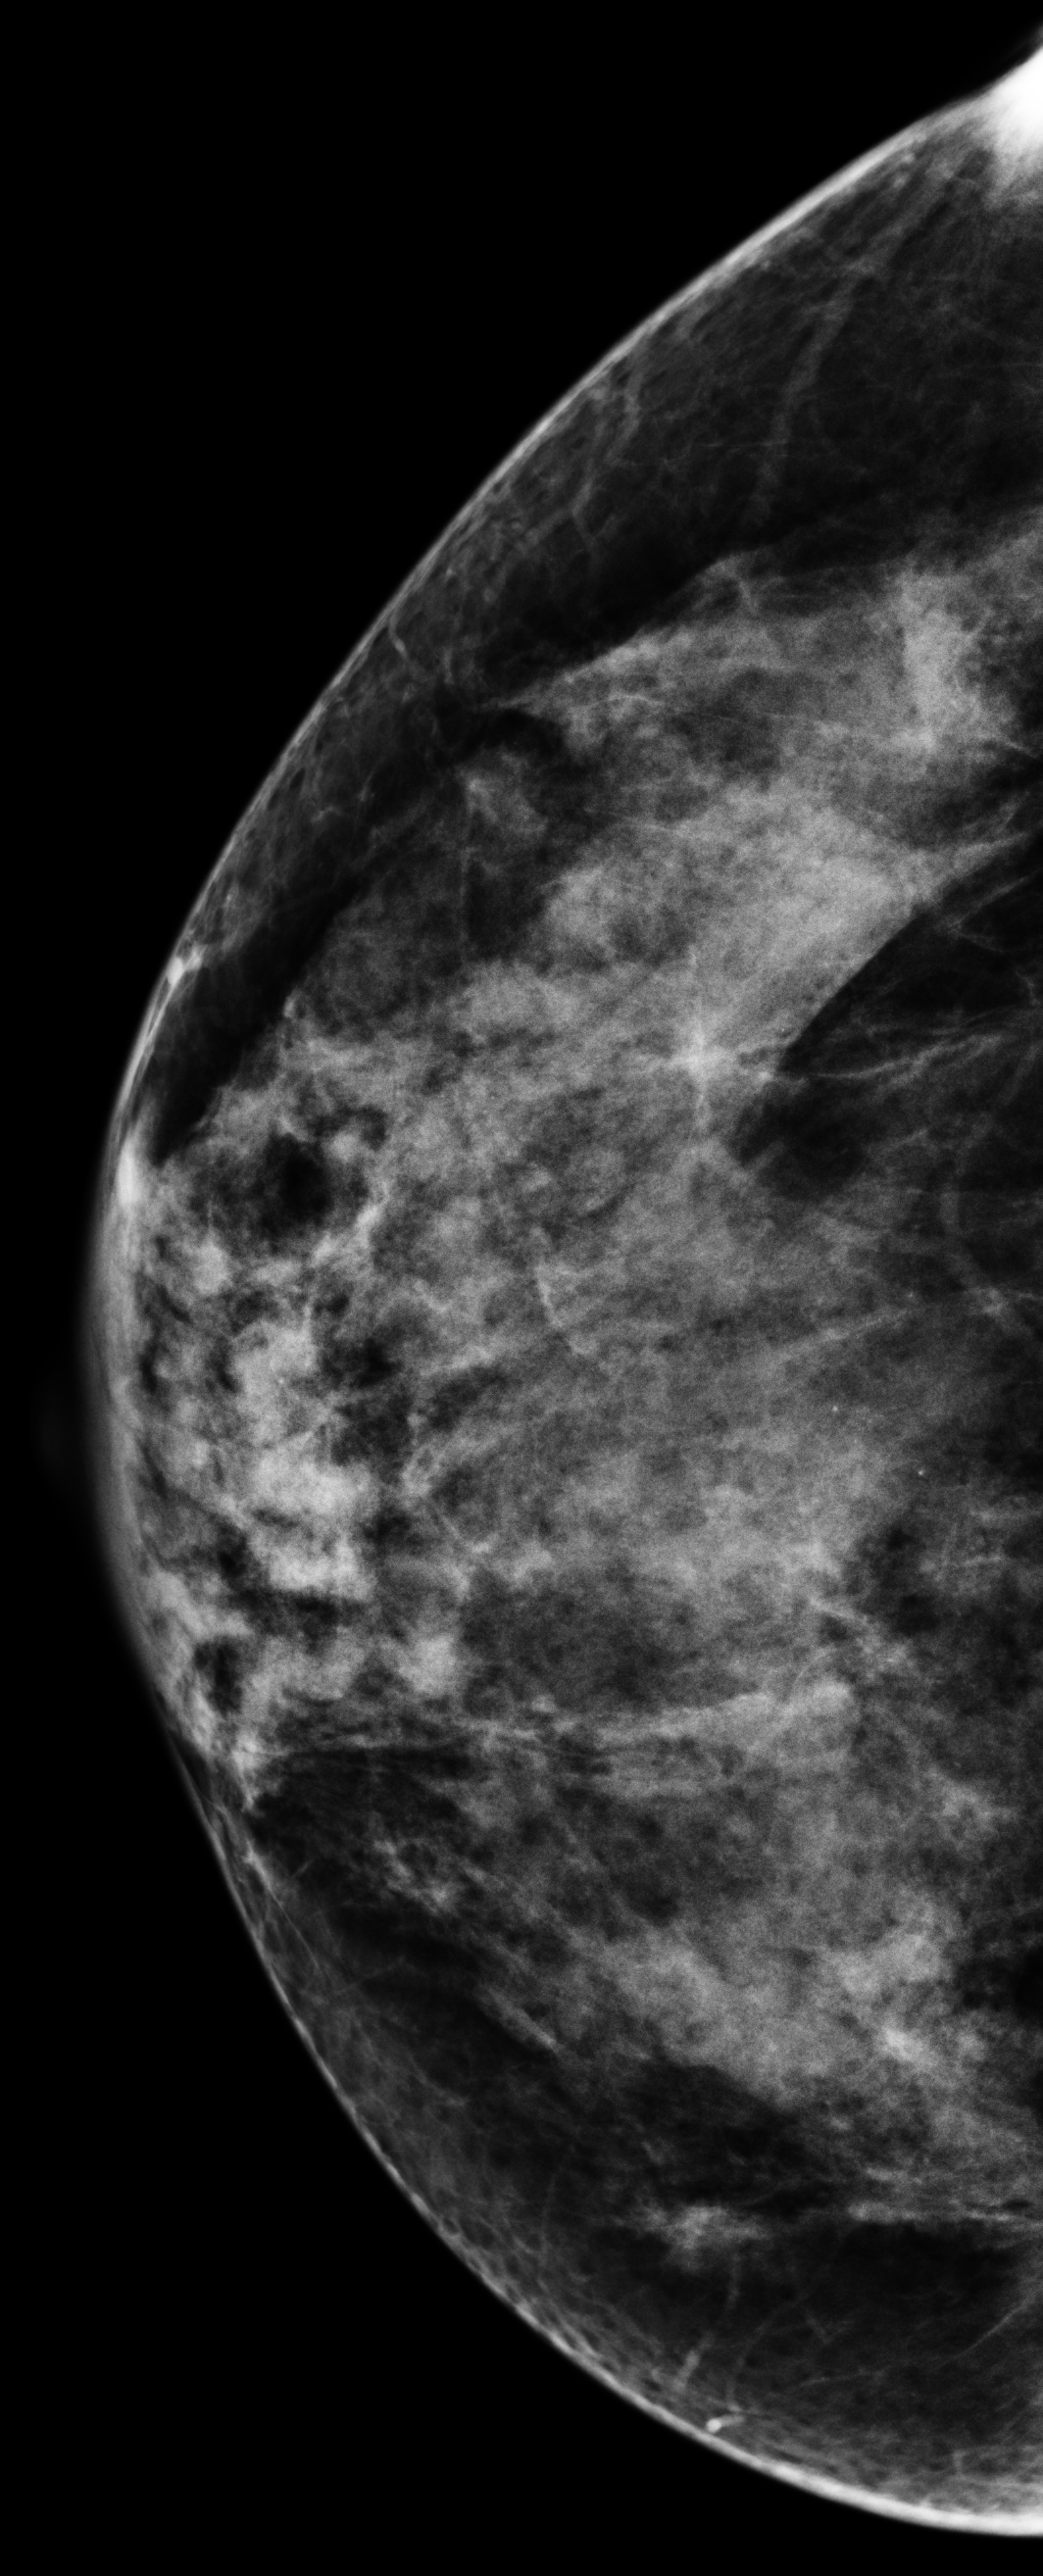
Digital mammography, right breast, craniocaudal projection.
Mammography unit: Hologic.
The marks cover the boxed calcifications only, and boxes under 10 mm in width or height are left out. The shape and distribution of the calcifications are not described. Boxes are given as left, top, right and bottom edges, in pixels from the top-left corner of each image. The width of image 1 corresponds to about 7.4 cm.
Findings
Marked in image 1: microcalcifications, at {"left": 812, "top": 1393, "right": 1043, "bottom": 1571}.
Size of the box: about 17 x 13 mm (width x height).
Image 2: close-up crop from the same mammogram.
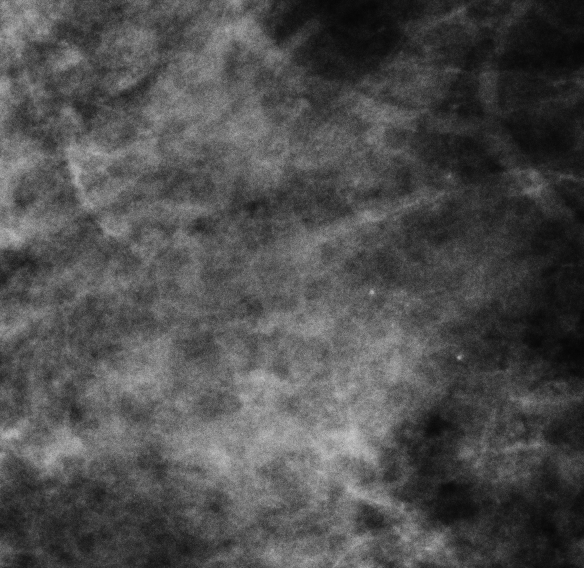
In image 2, the box around the marked calcifications lies at {"left": 348, "top": 276, "right": 584, "bottom": 458}.